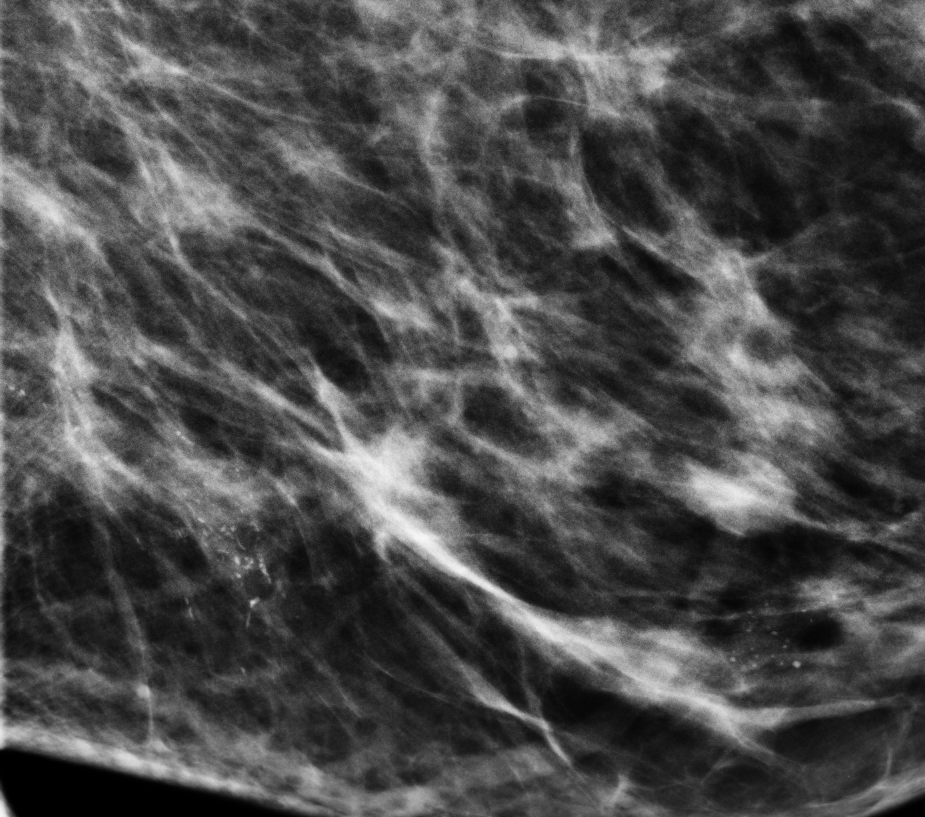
This image is cropped from a mammogram.
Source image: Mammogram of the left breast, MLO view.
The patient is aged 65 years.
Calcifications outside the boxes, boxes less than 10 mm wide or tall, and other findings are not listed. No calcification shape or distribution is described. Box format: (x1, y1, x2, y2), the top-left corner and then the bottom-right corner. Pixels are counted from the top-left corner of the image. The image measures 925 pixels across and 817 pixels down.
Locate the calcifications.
In the image, one box marks calcifications, at (5, 371, 311, 684).